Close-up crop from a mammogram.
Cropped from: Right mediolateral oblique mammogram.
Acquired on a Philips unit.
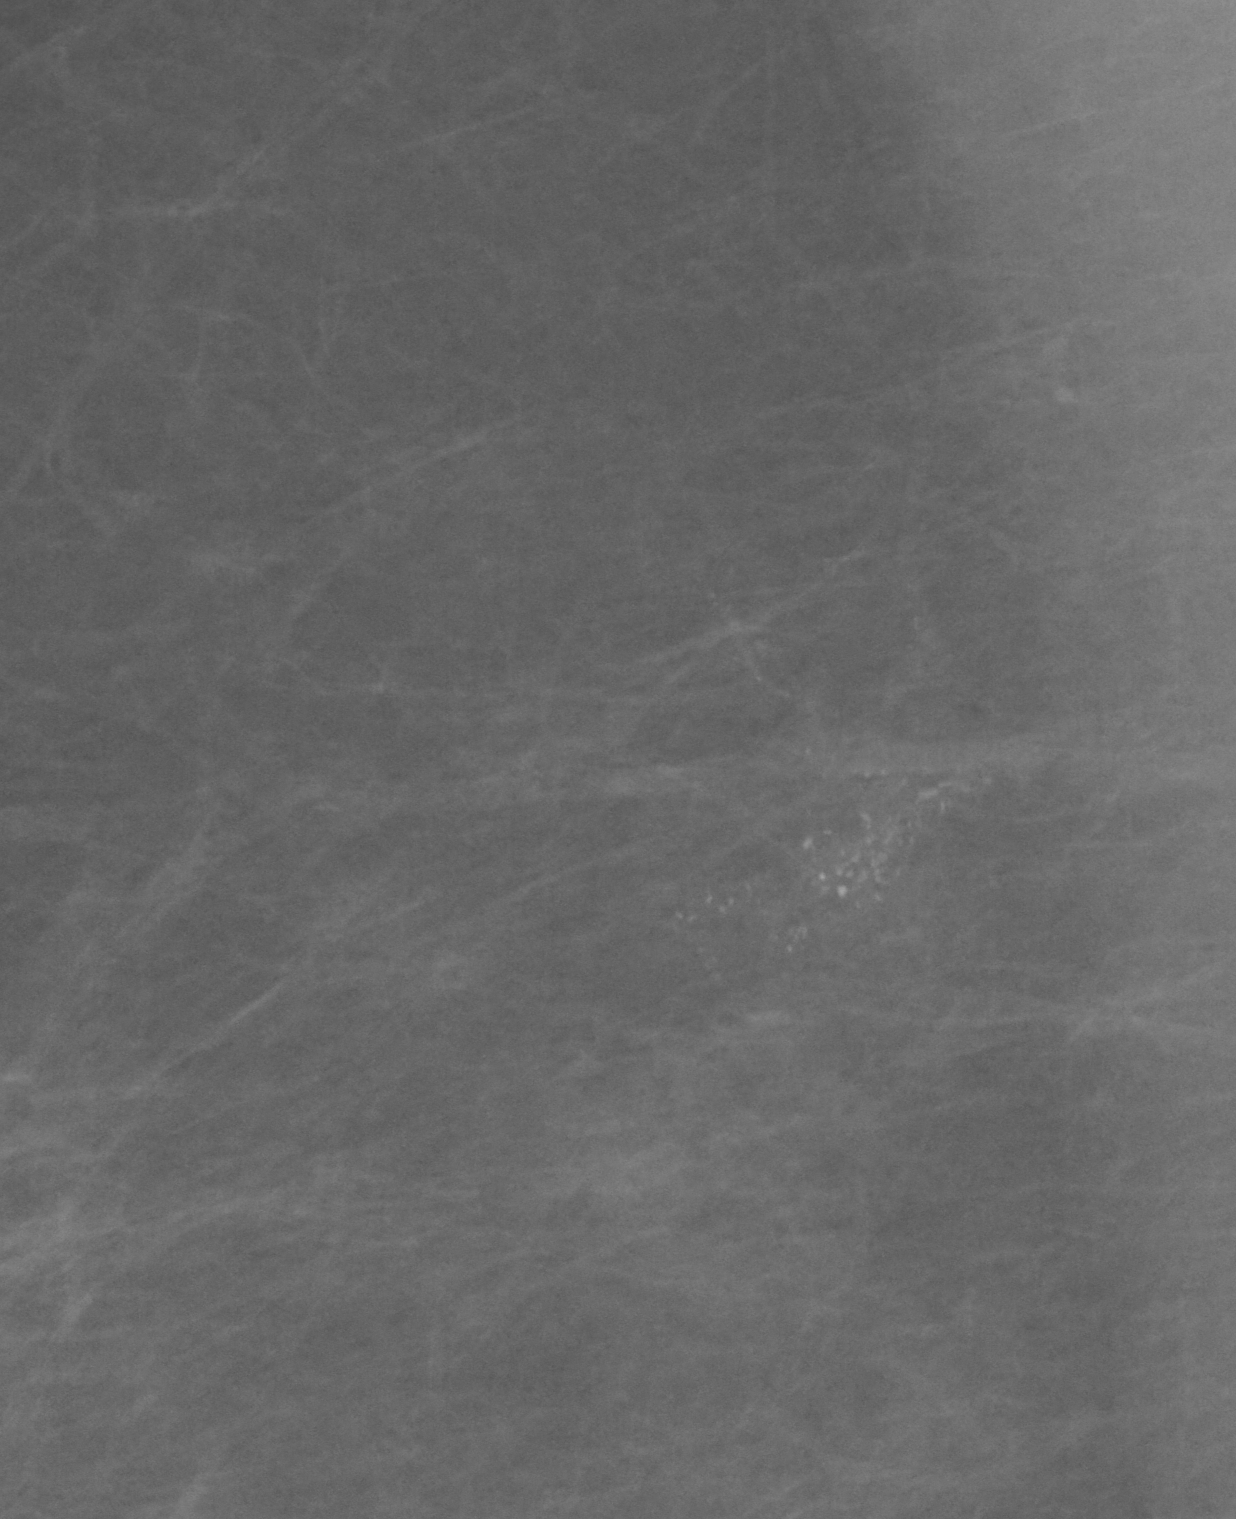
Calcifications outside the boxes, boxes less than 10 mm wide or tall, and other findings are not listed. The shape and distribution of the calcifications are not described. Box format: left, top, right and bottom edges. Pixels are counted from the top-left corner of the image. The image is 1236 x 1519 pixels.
In the image, one box marks calcifications, at (left=655, top=747, right=1012, bottom=970).